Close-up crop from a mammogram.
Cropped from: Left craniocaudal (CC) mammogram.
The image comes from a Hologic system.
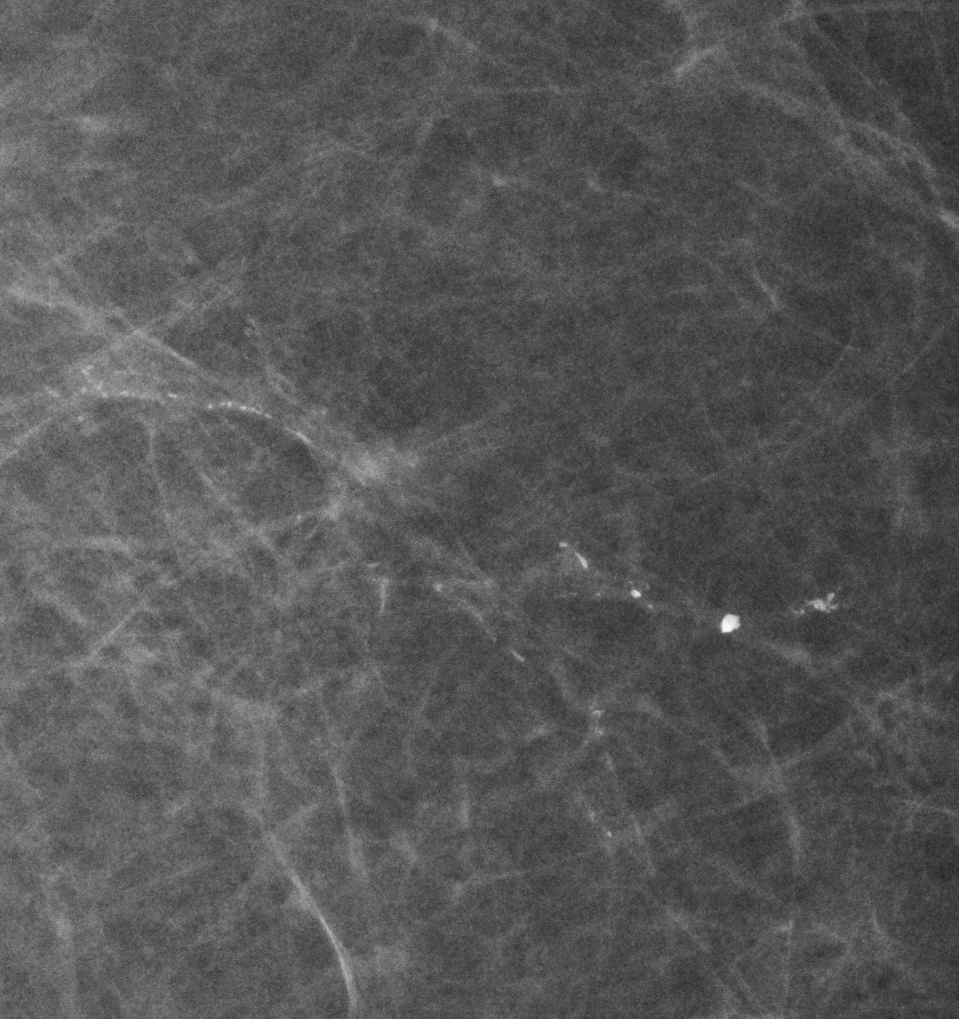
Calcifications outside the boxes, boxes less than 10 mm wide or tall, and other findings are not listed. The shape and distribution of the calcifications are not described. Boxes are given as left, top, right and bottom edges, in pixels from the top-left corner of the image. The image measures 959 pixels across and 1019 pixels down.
{"finding": "calcifications", "boxes": [{"left": 30, "top": 331, "right": 374, "bottom": 502}, {"left": 489, "top": 523, "right": 885, "bottom": 813}]}